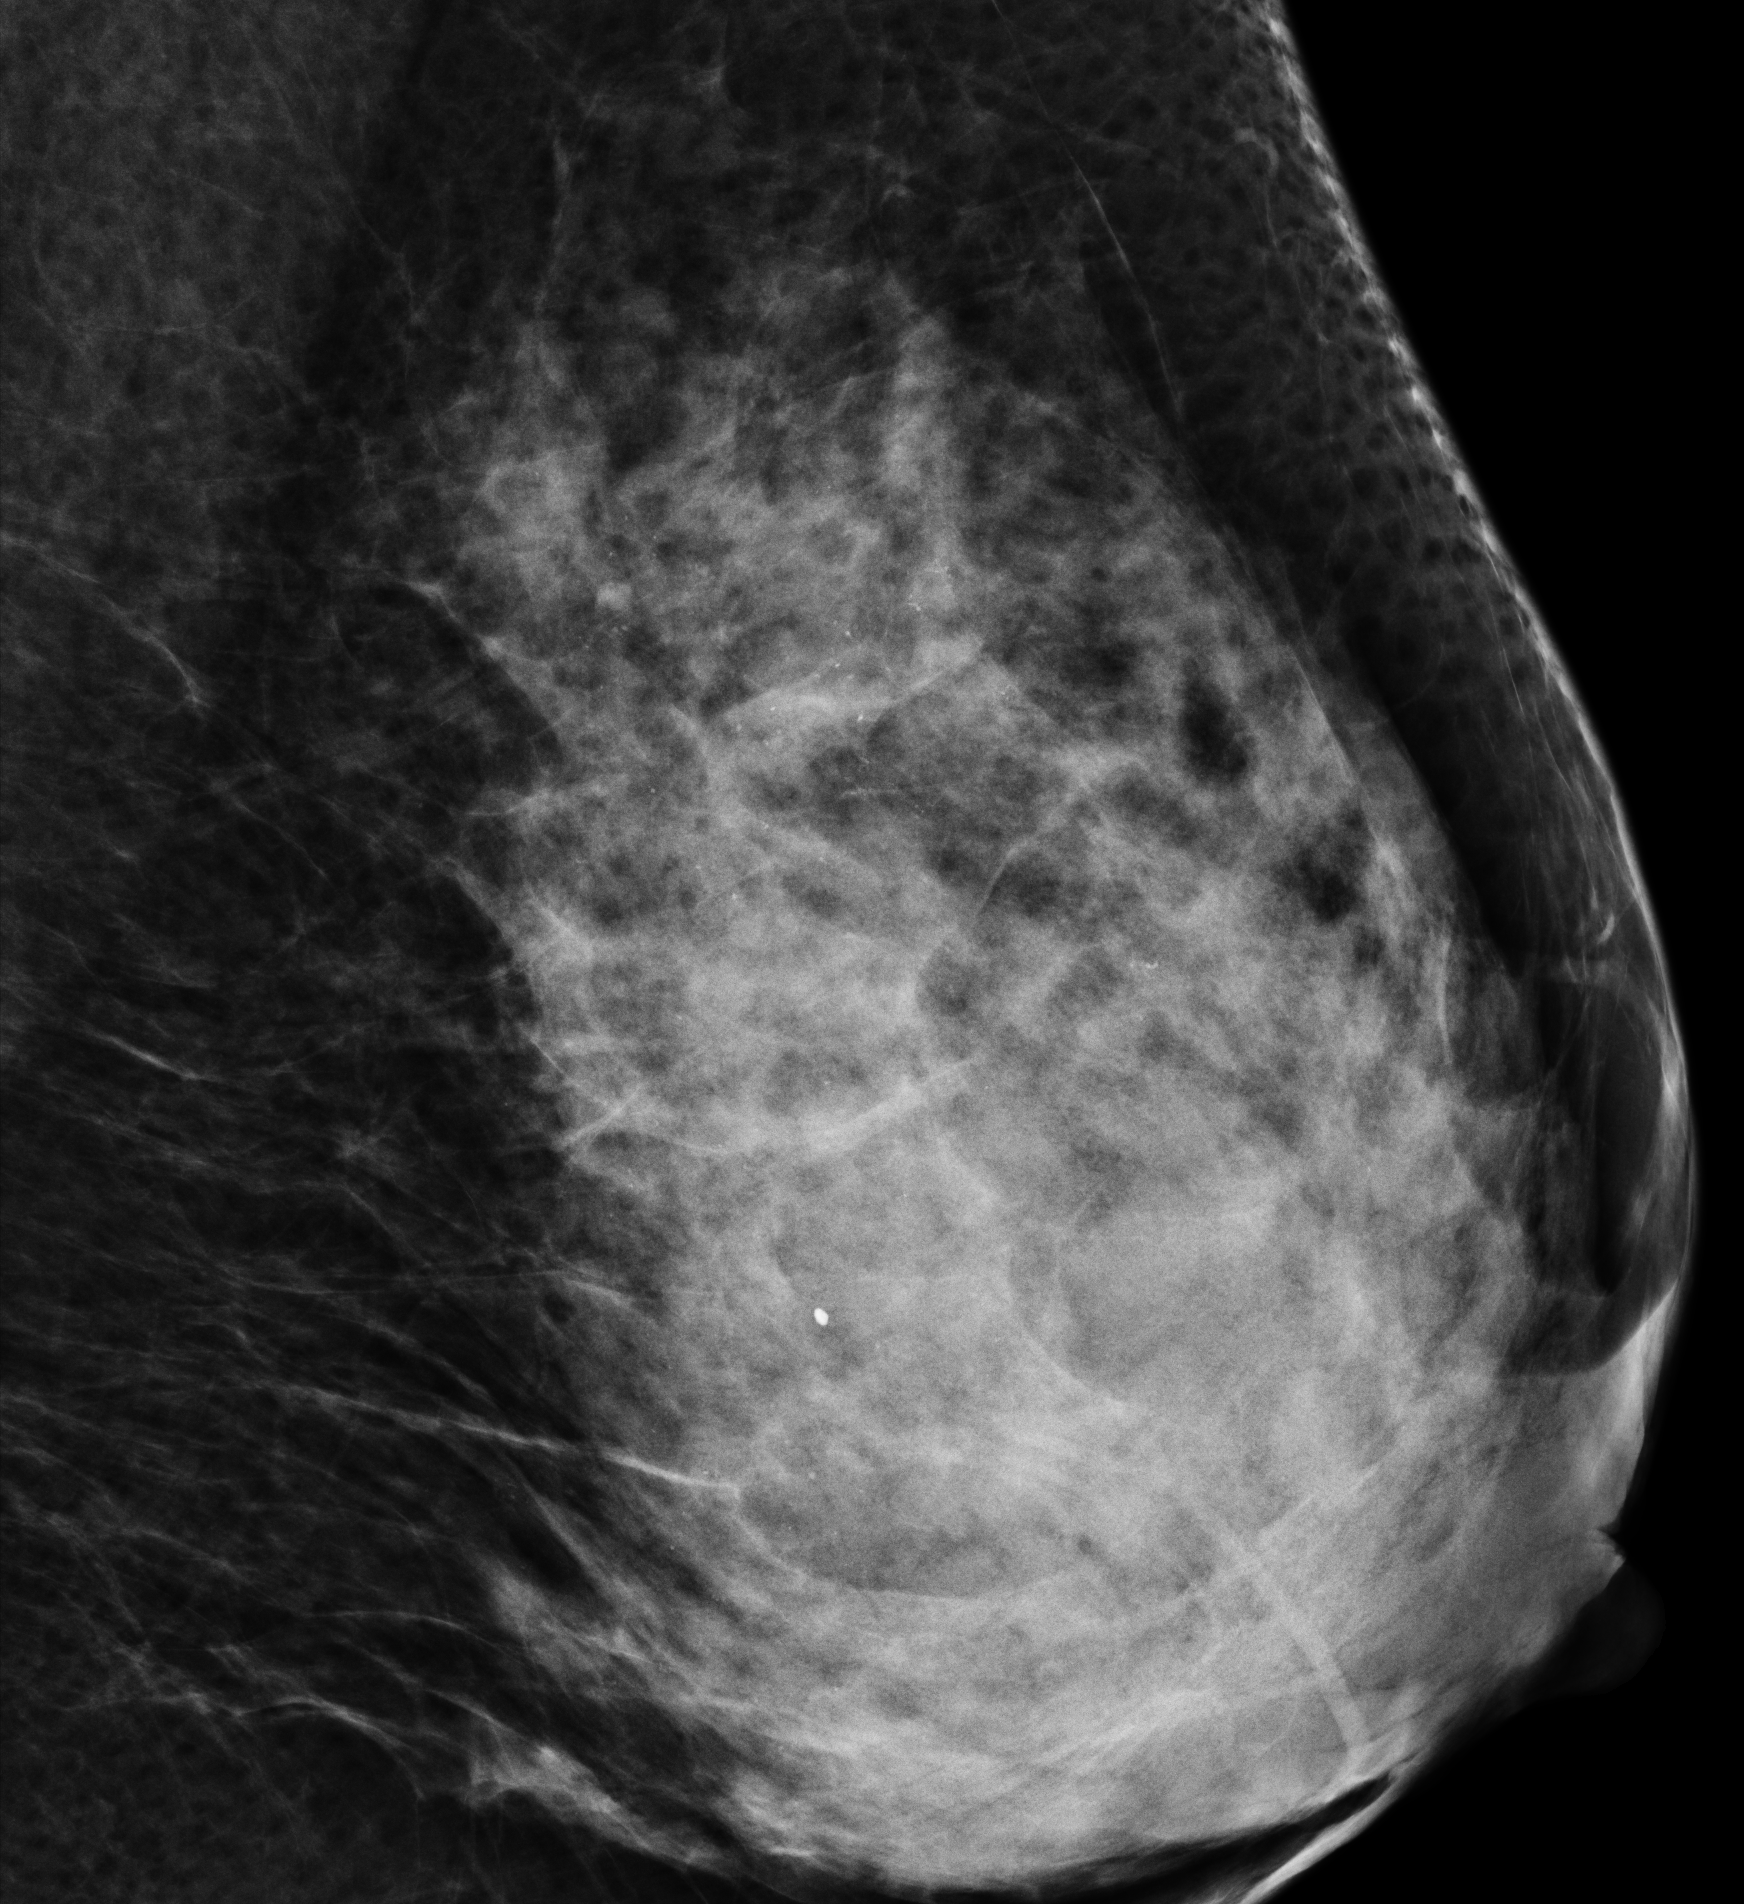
Cropped detail of a digital mammogram.
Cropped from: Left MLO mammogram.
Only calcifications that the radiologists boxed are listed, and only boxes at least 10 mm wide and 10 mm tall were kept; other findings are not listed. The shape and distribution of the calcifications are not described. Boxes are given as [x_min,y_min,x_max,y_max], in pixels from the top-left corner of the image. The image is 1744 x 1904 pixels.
In the image, one box marks calcifications, at [553,406,1192,1068].